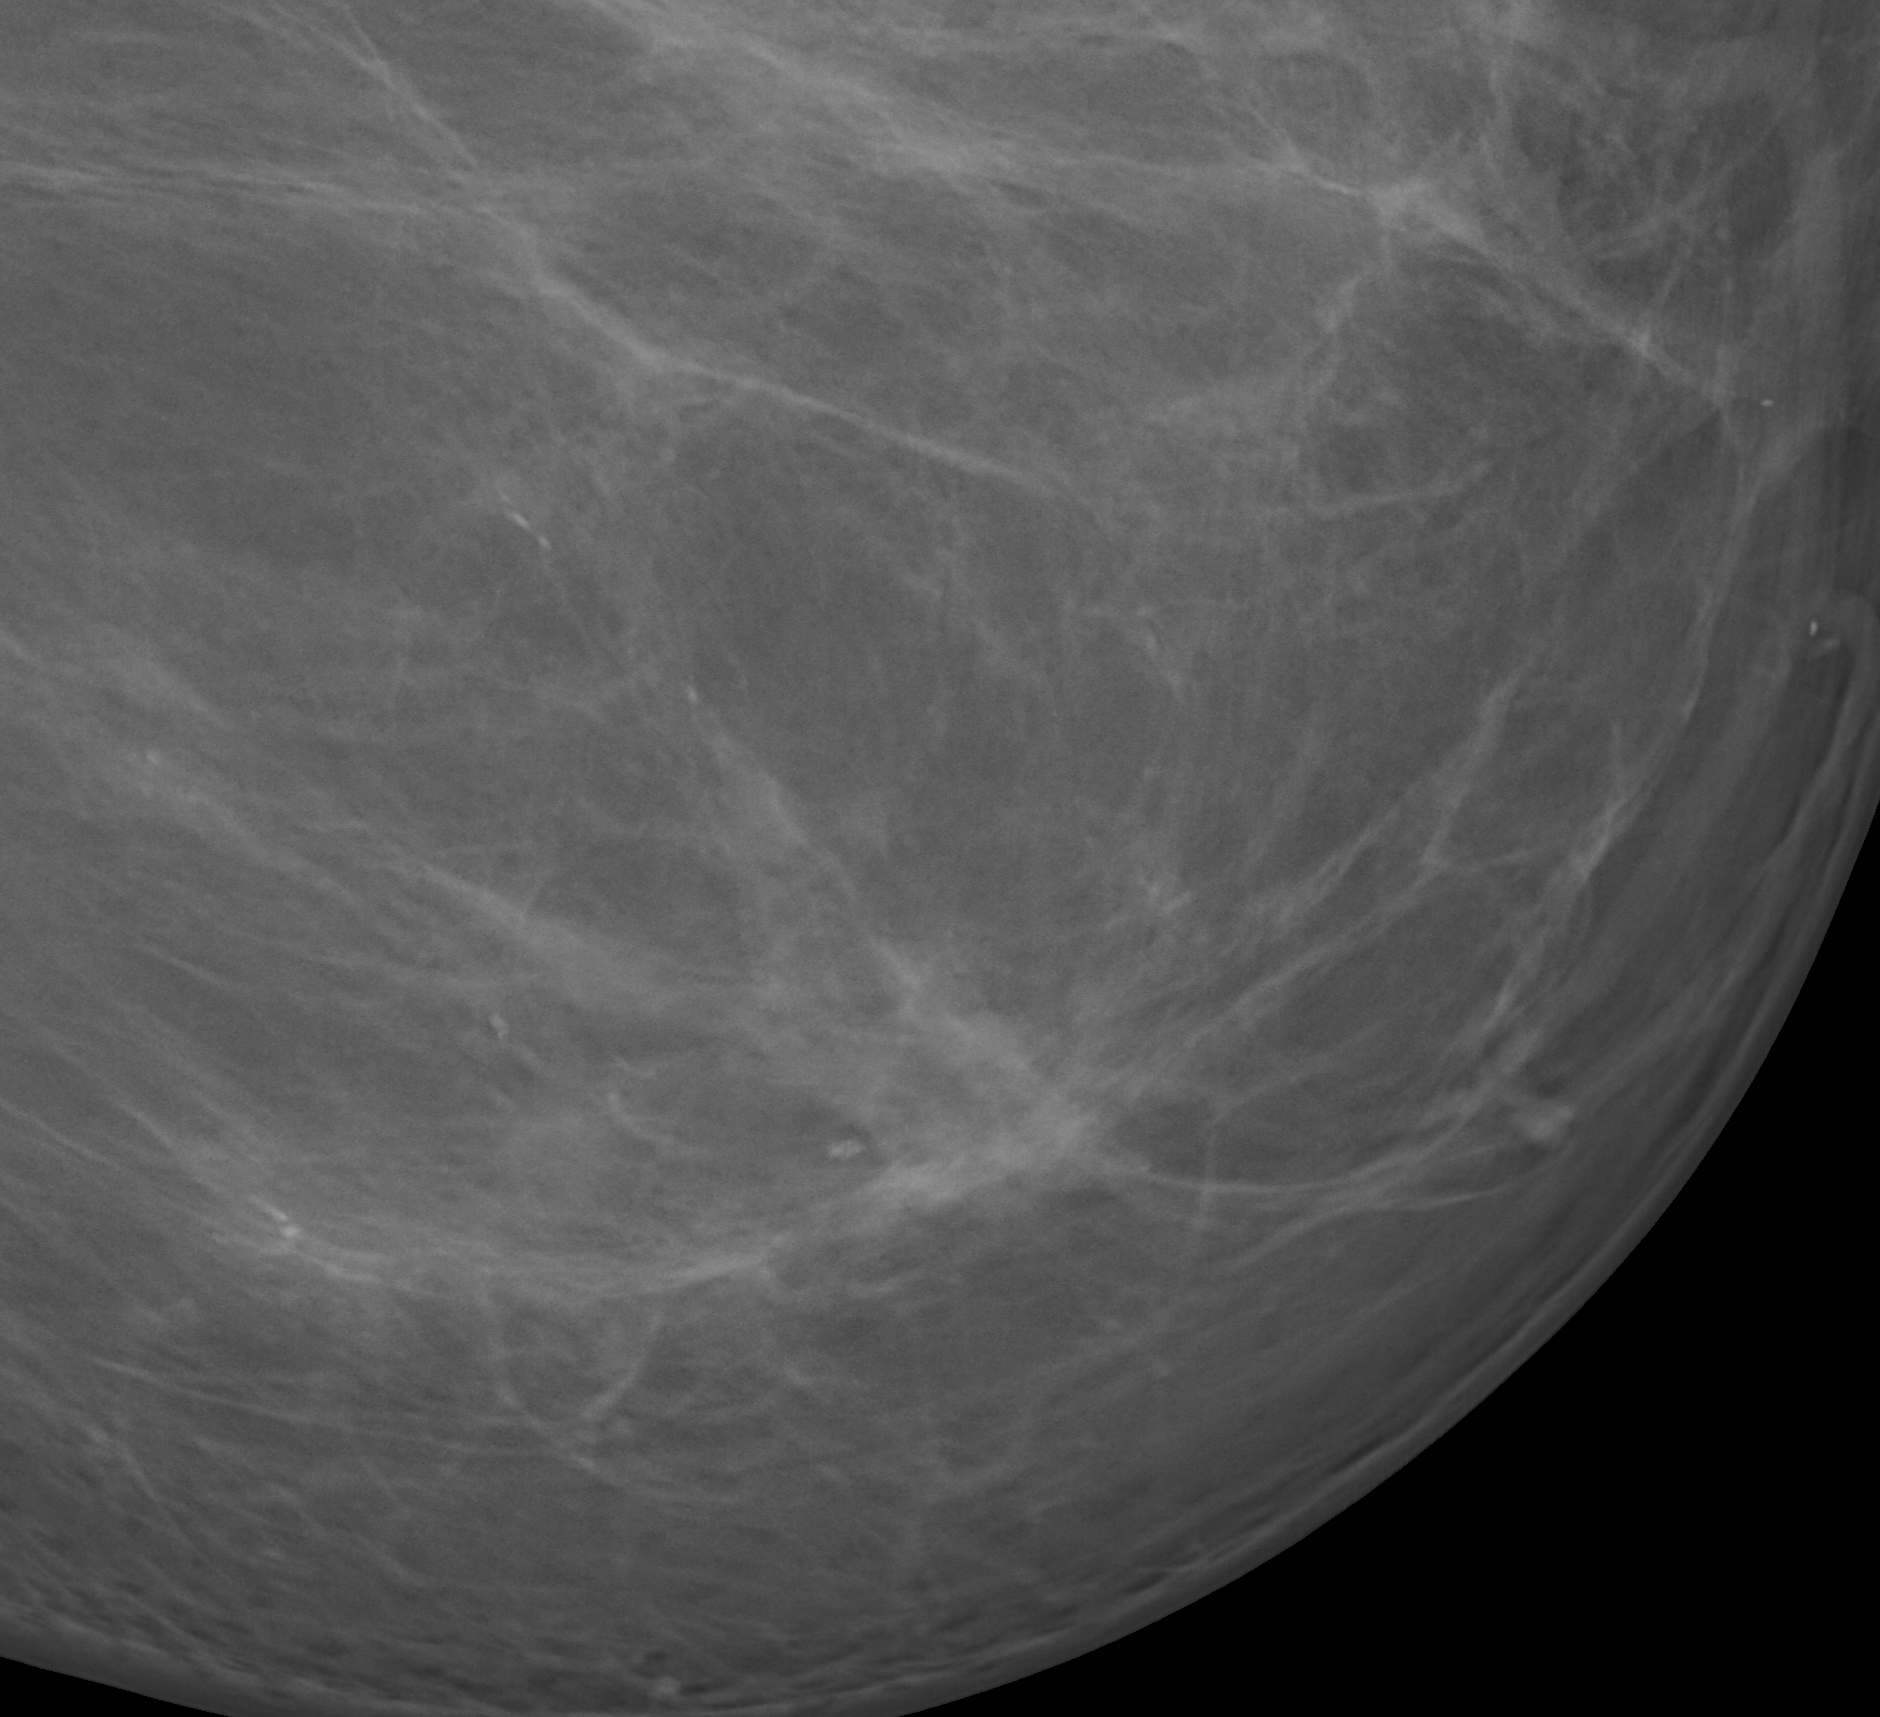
Part of a mammogram, cropped from the full view.
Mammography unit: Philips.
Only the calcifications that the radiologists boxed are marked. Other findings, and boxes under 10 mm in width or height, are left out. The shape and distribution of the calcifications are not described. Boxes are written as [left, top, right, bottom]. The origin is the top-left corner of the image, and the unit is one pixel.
The radiologists marked microcalcifications: [159, 1145, 574, 1368].